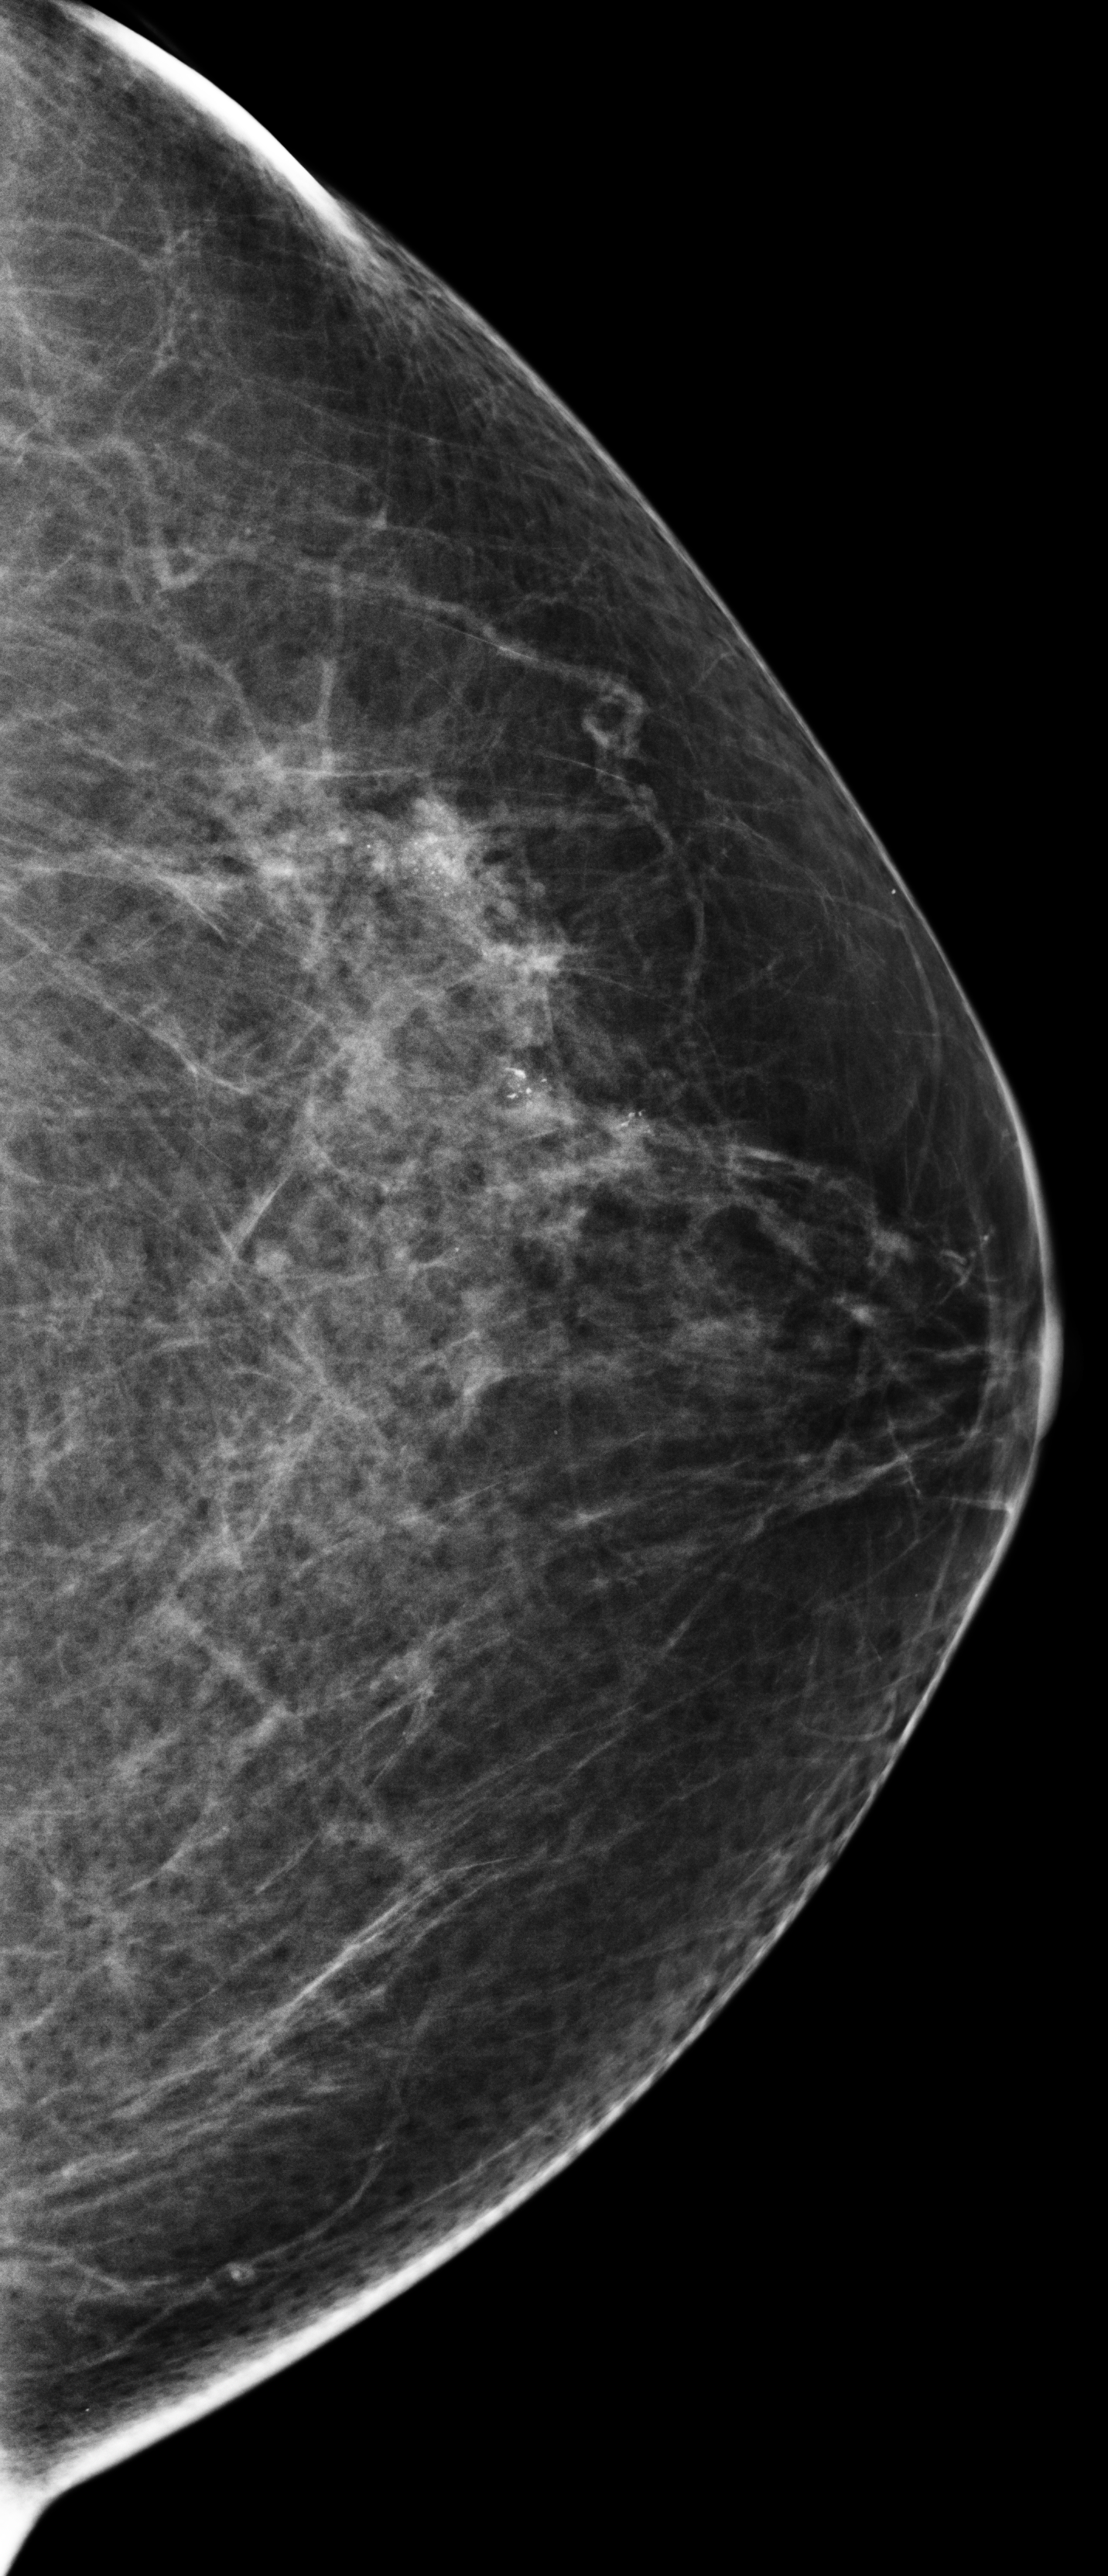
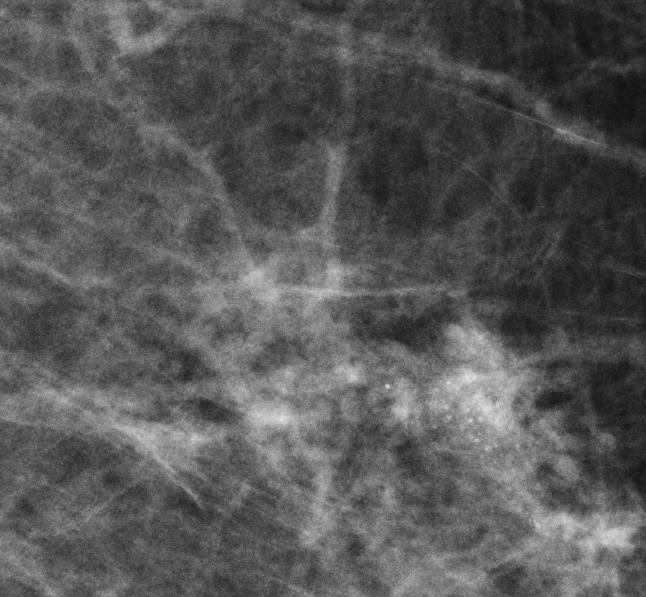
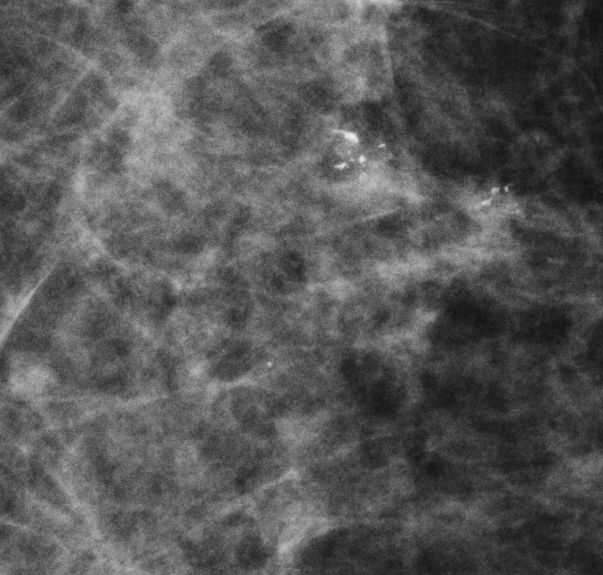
Digital mammography, left breast, CC projection.
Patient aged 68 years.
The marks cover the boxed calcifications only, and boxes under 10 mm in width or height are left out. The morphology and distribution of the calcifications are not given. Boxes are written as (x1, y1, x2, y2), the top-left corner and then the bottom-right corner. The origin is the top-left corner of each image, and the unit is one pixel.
In image 1, two boxes mark calcifications, at (315, 784, 504, 930) and (467, 1016, 686, 1204).
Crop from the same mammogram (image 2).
The marked calcifications lie within (318, 306, 563, 494) in image 2.
Image 2 contains the first of the boxes listed for image 1.
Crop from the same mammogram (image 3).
In image 3, one box marks calcifications, at (282, 63, 566, 305).
Image 3 contains the second of the boxes listed for image 1.